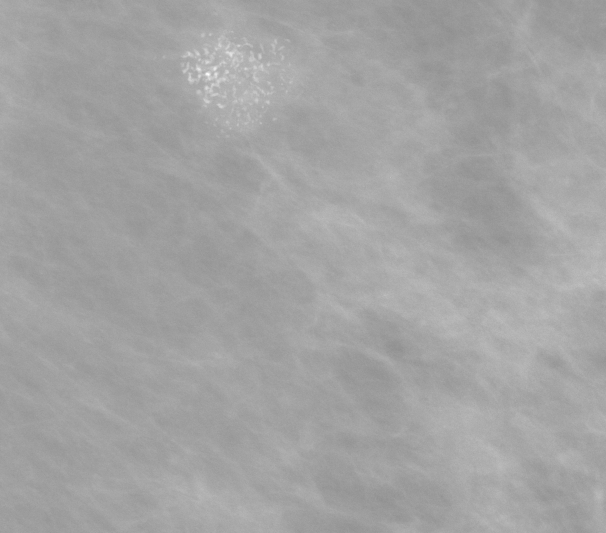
Close-up crop from a mammogram.
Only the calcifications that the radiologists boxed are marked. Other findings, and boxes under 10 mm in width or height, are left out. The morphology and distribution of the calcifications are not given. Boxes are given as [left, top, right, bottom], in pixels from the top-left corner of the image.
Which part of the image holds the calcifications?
The radiologists marked microcalcifications: [173, 29, 298, 141].